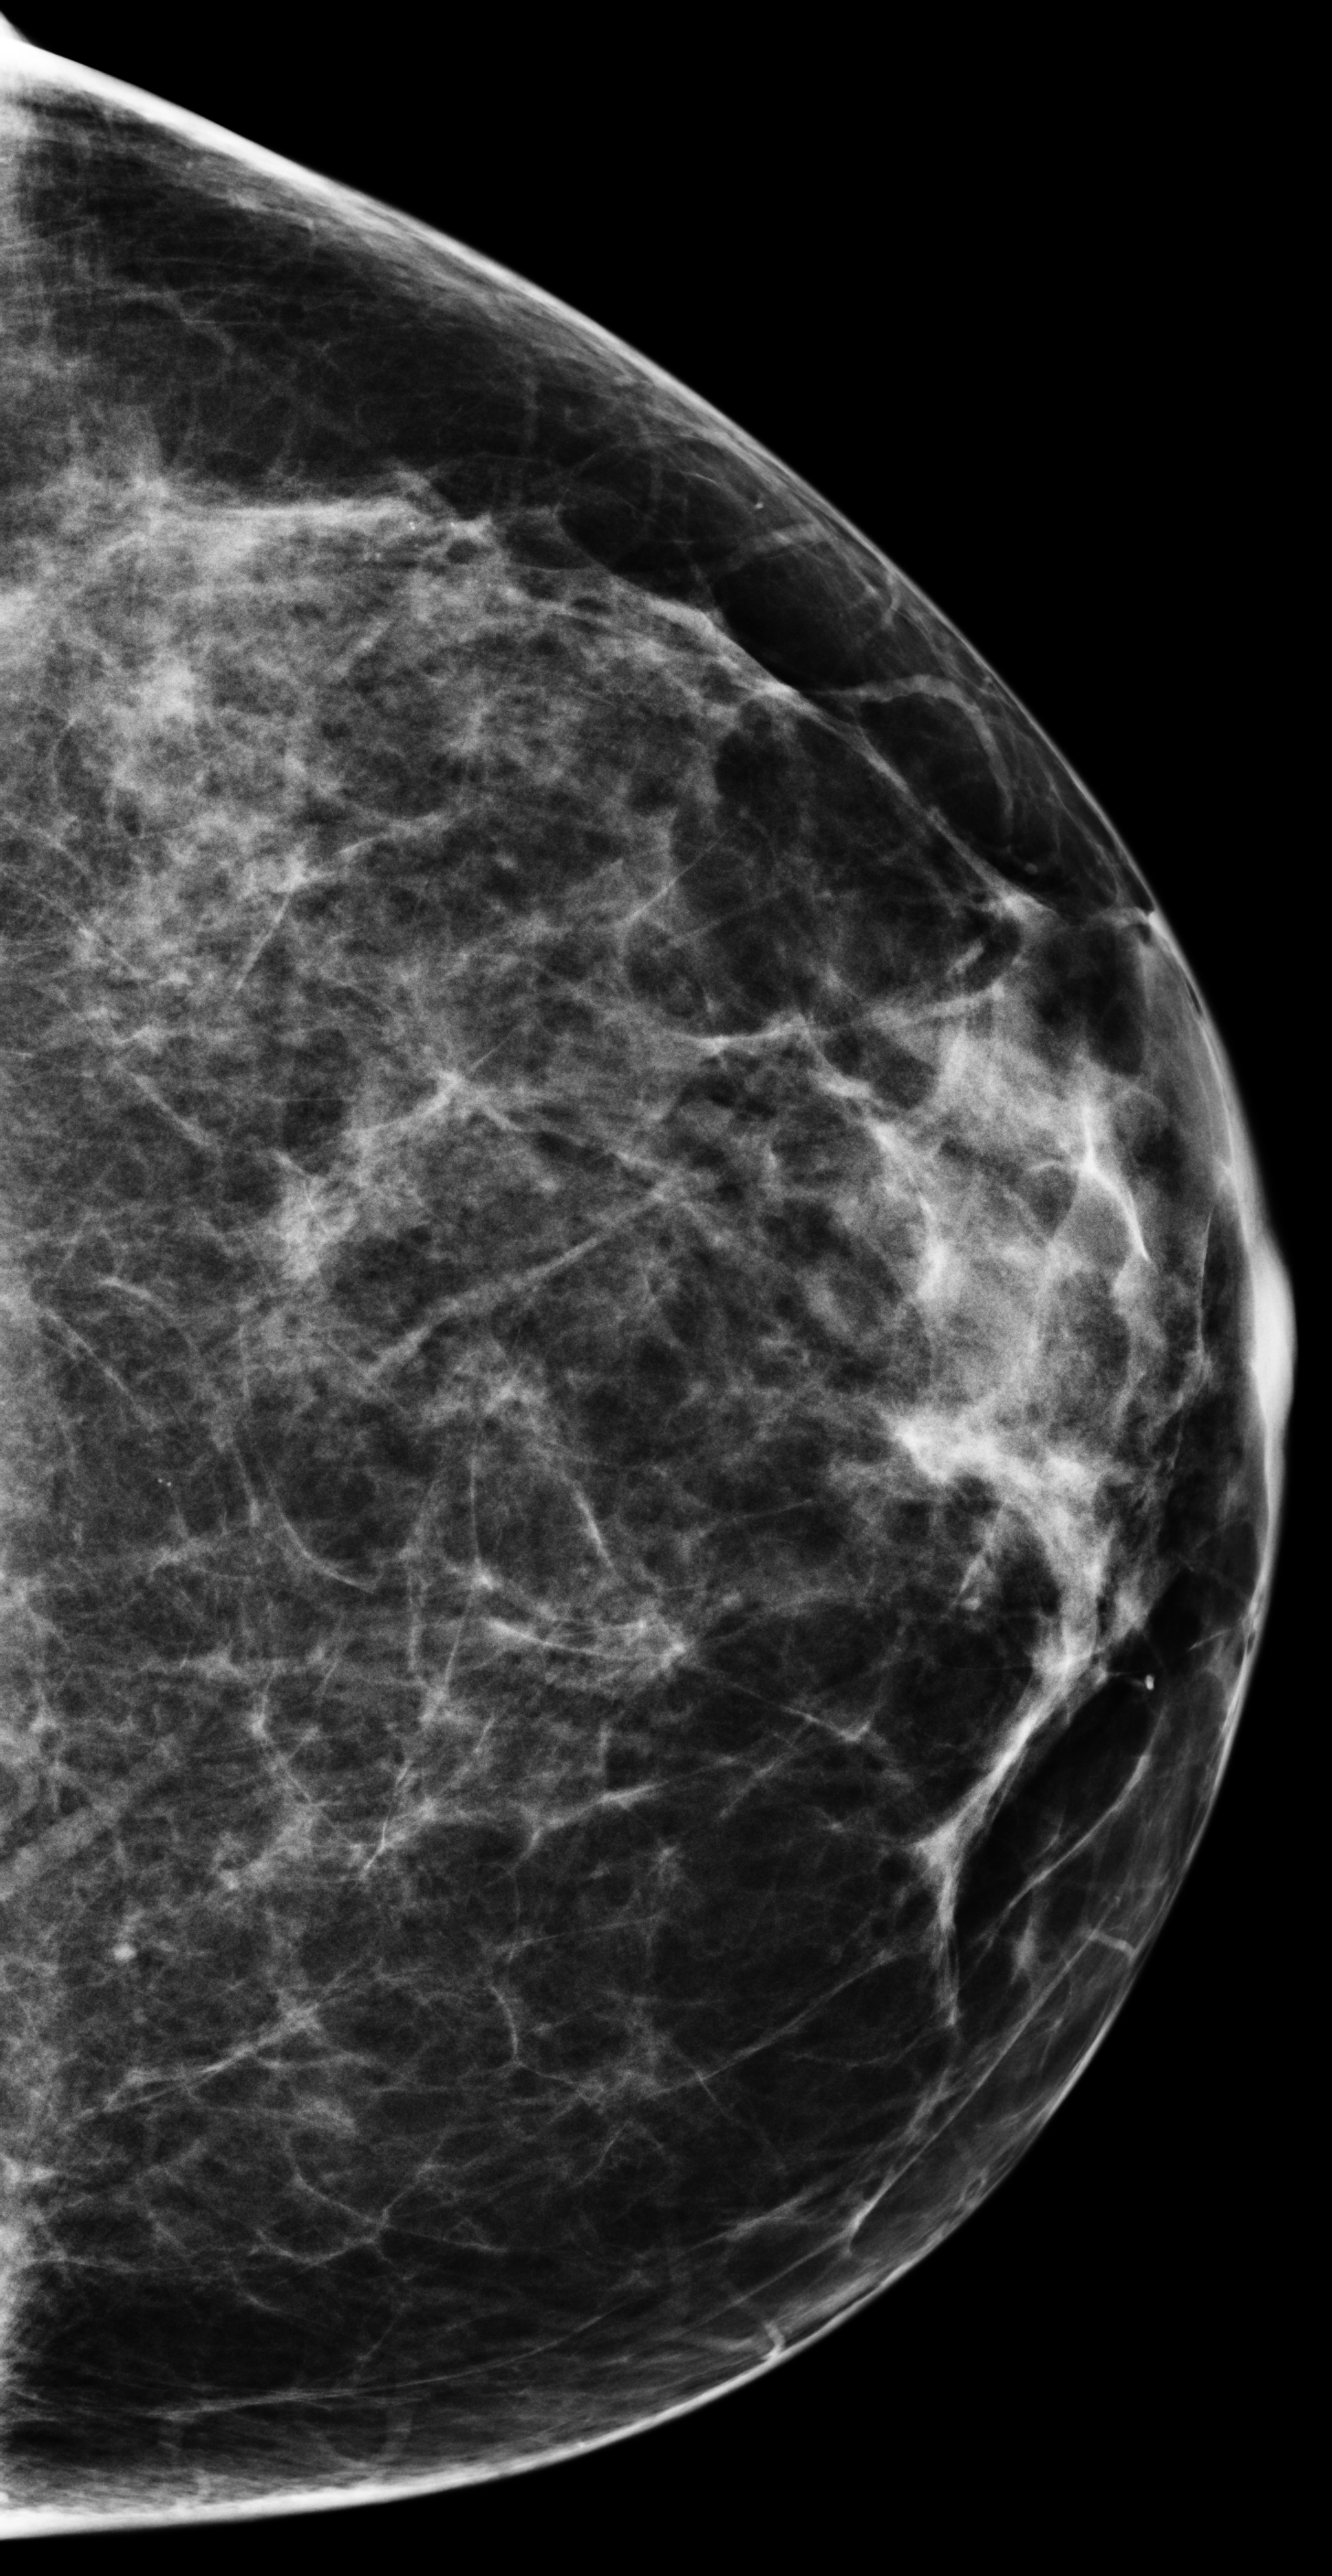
Left craniocaudal mammogram.
Acquired on a Hologic unit.
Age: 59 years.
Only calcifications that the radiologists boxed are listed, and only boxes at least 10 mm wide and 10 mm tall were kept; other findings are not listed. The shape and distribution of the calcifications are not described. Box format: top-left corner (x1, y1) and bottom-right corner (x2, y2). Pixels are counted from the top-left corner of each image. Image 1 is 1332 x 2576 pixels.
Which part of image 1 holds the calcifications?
The radiologists marked calcifications in image 1: {"x1": 294, "y1": 464, "x2": 585, "y2": 640}.
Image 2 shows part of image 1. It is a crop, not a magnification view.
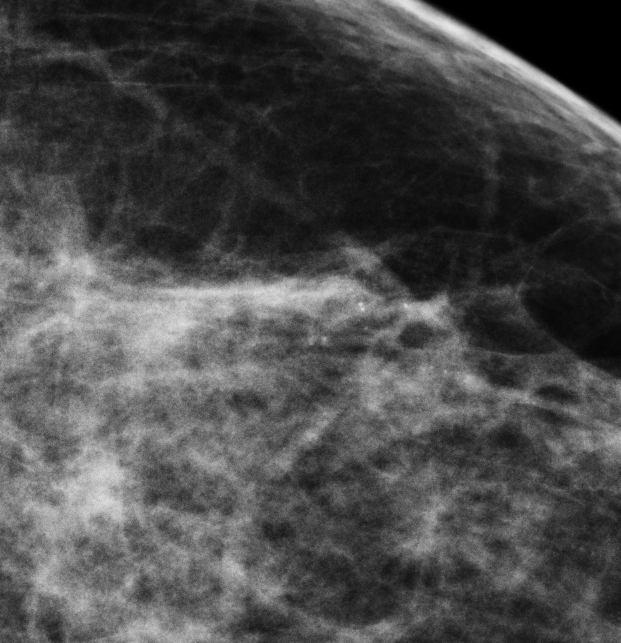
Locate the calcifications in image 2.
The radiologists marked calcifications in image 2: {"x1": 232, "y1": 239, "x2": 551, "y2": 432}.